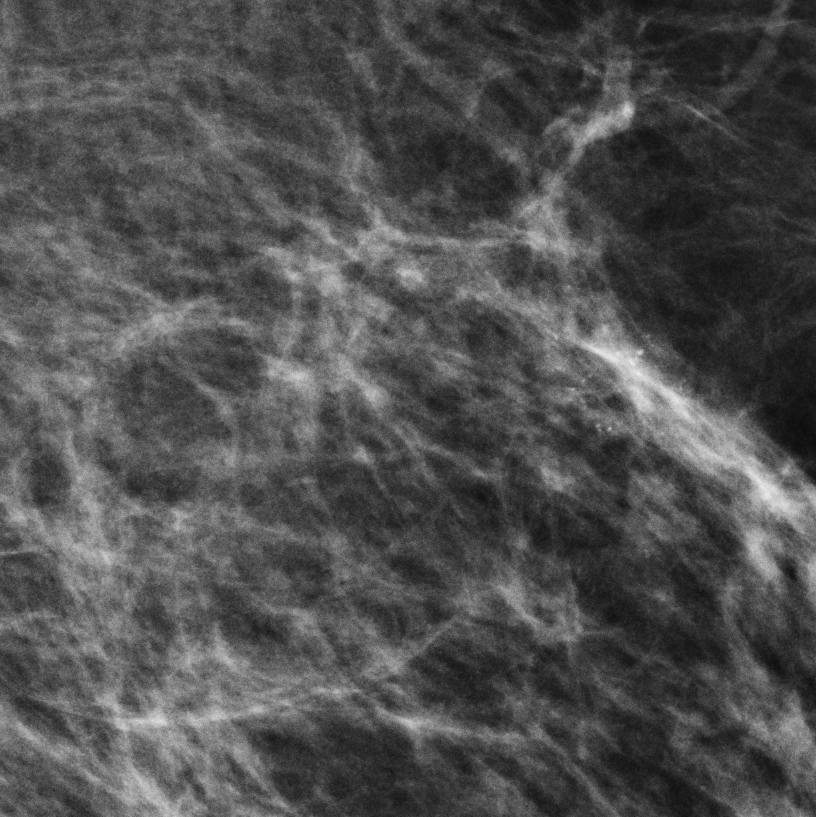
Close-up crop from a mammogram.
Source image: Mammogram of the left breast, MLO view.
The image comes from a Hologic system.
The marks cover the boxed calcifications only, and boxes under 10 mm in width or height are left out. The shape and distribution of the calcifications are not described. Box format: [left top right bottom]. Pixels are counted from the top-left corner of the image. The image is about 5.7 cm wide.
Marked calcifications: [521 265 725 464]
Box size (width x height): about 14 x 14 mm